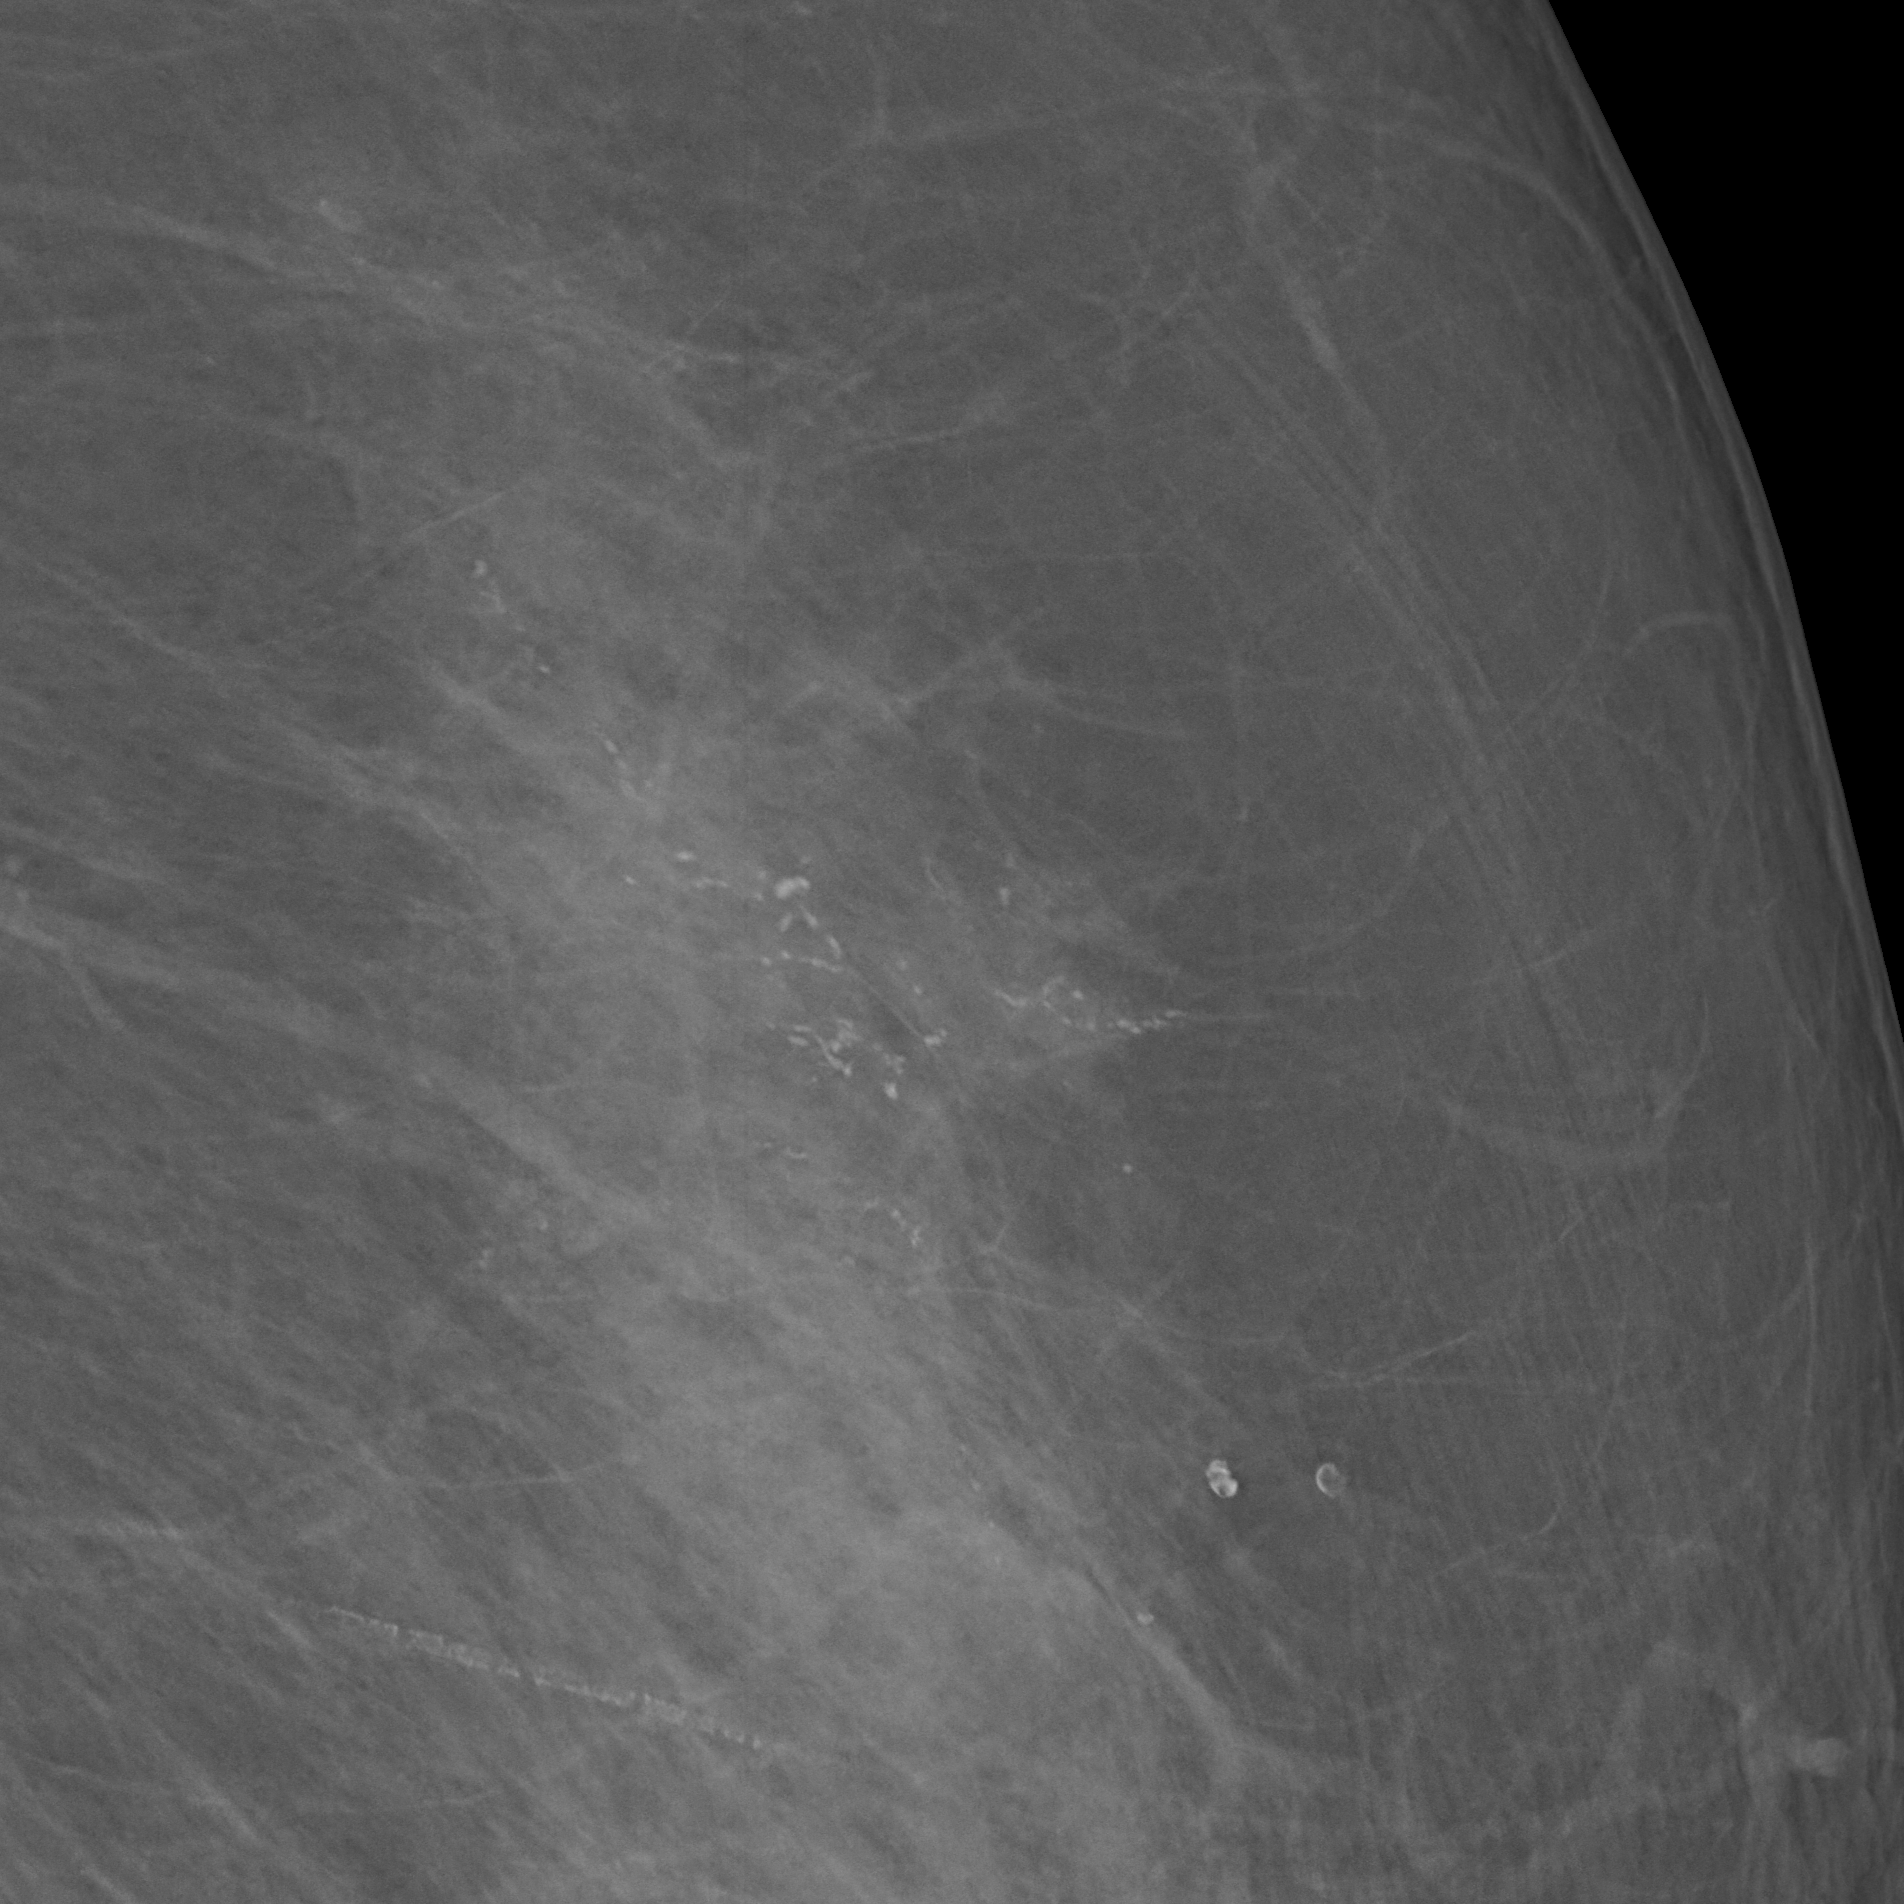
This image is cropped from a mammogram.
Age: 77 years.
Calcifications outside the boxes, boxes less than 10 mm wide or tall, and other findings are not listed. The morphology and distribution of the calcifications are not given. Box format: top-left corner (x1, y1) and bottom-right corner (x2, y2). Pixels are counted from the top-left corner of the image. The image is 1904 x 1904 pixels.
Marked calcifications: {"x1": 397, "y1": 472, "x2": 1186, "y2": 1332}